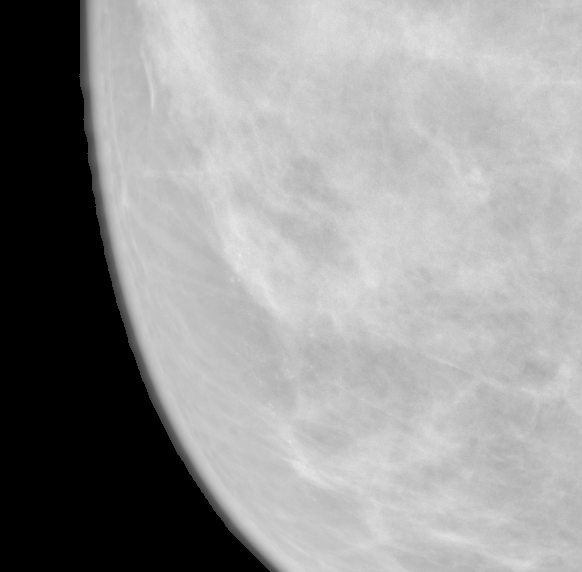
Cropped detail of a digital mammogram.
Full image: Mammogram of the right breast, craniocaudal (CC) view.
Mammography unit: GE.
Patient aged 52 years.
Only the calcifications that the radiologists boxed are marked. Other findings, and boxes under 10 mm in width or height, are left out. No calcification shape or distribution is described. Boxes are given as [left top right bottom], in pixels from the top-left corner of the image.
Marked microcalcifications: [208 224 335 348]